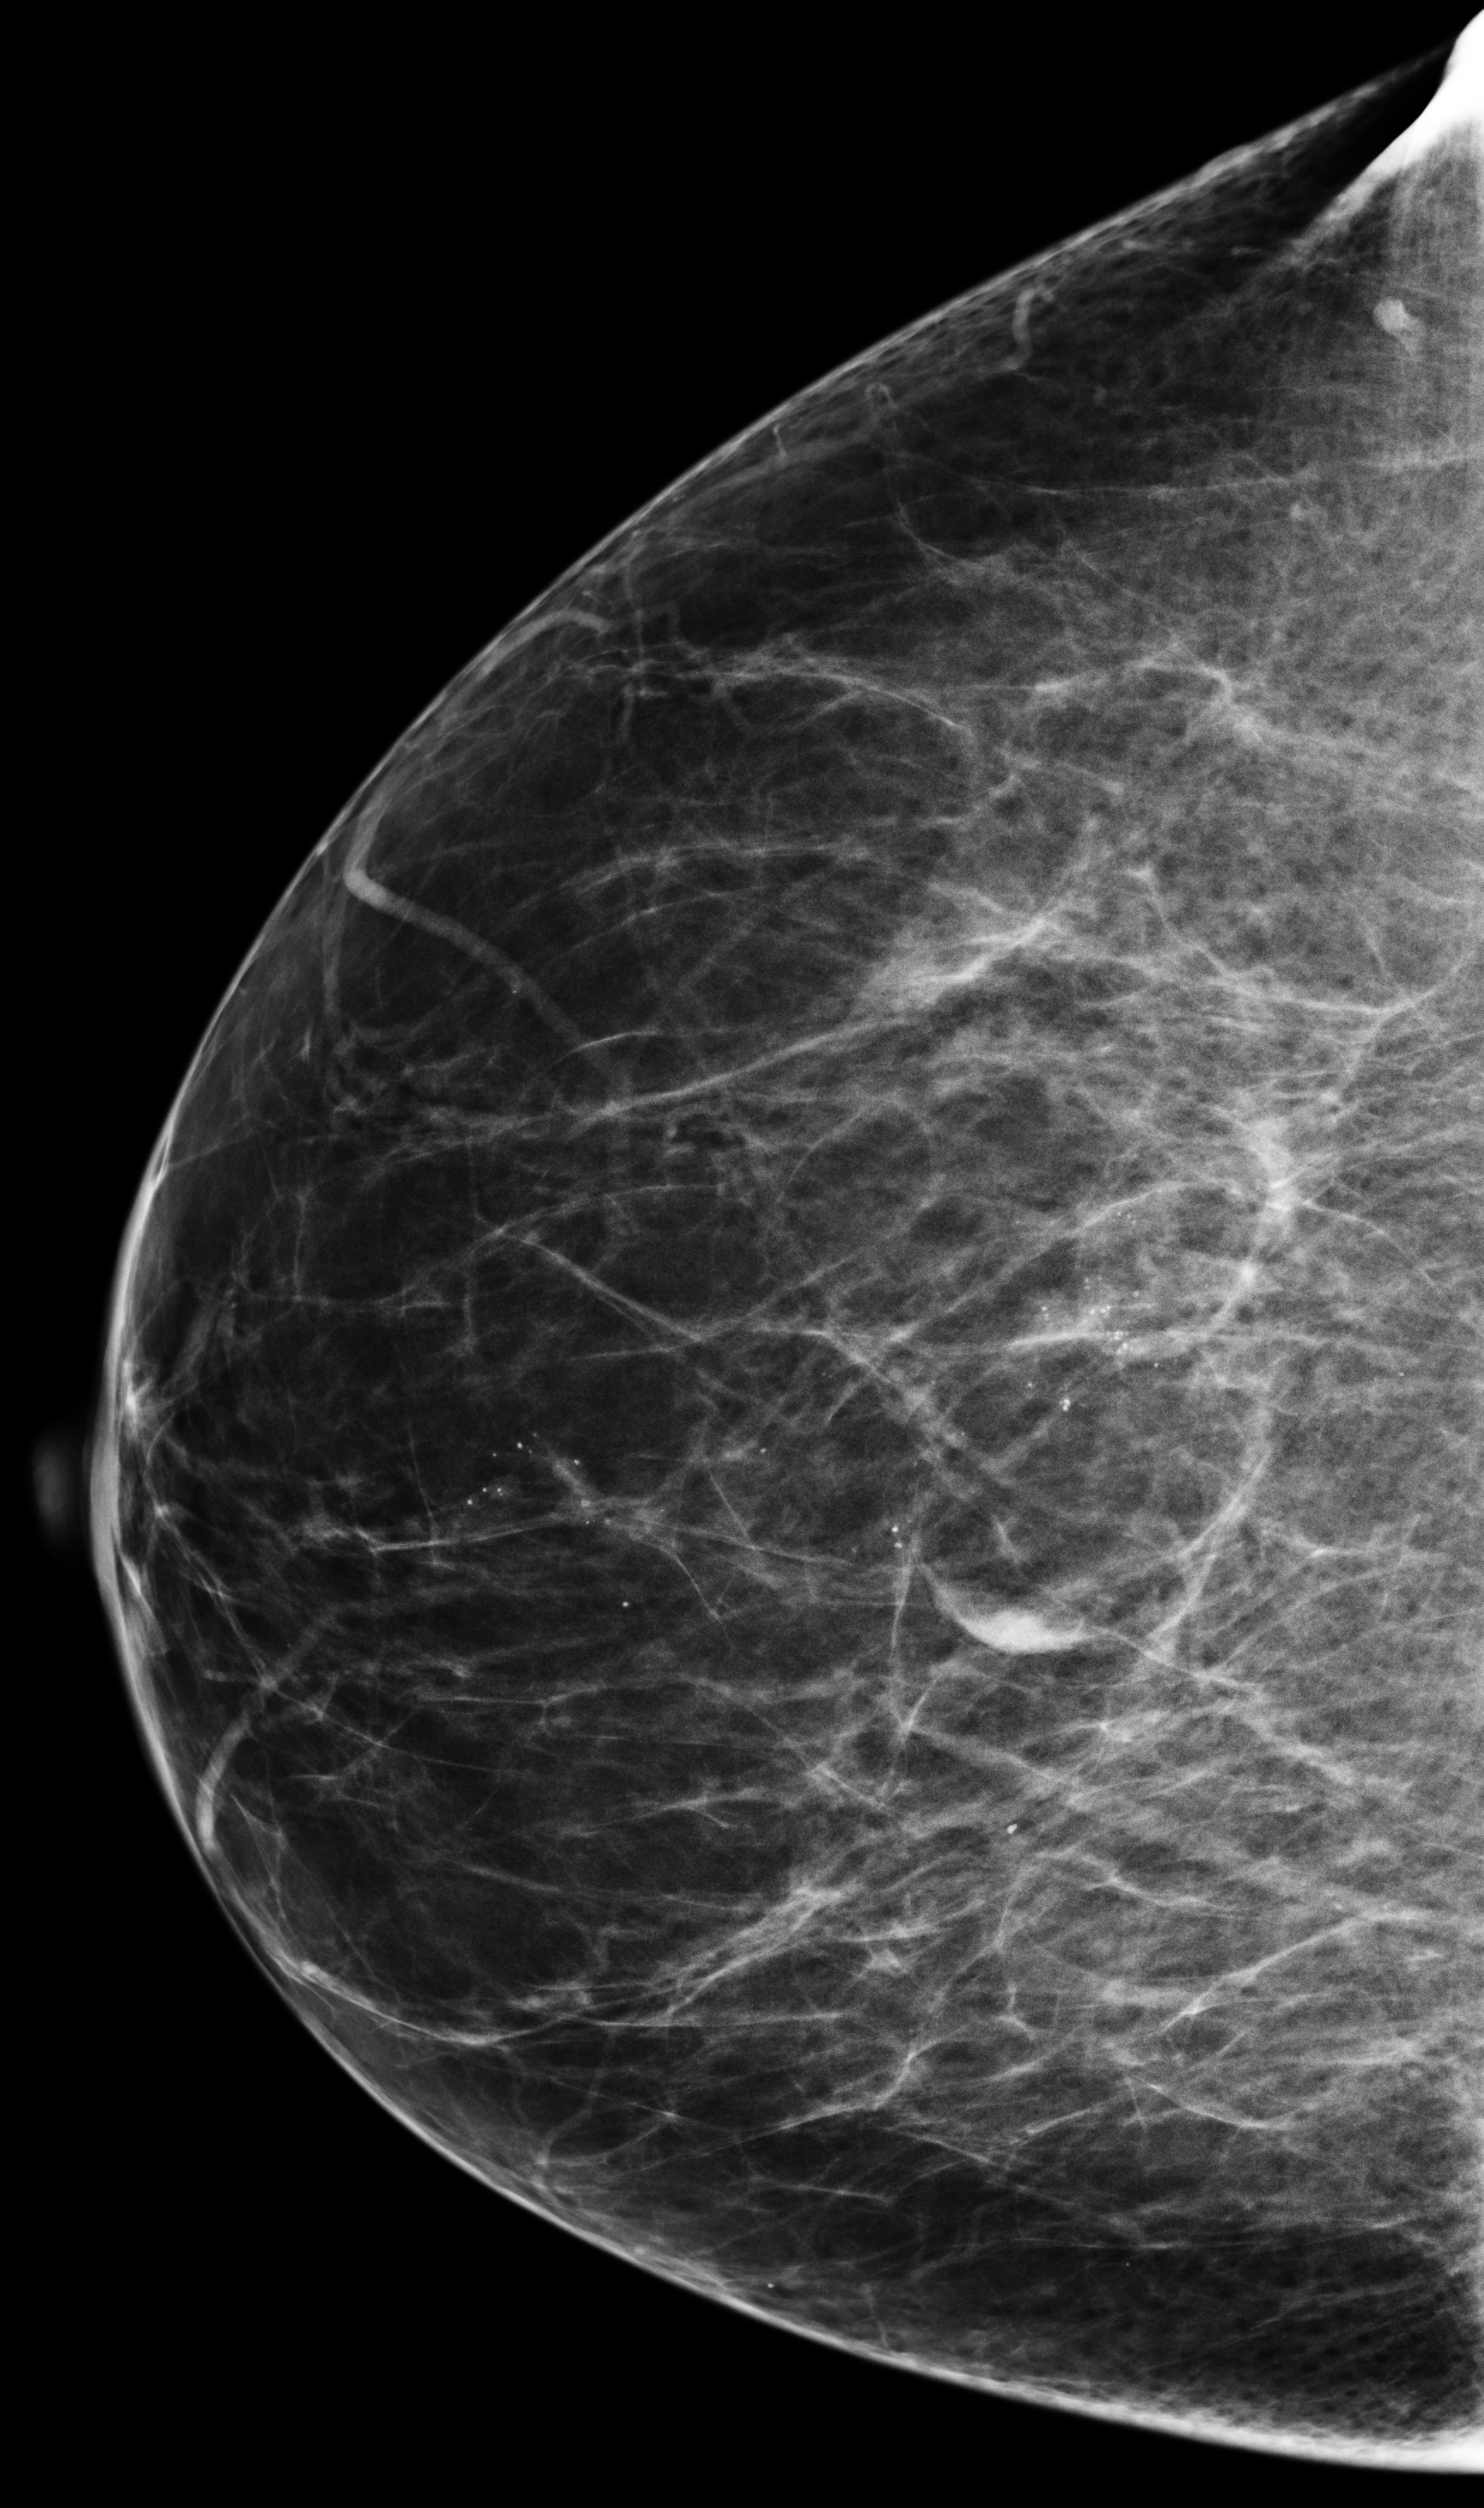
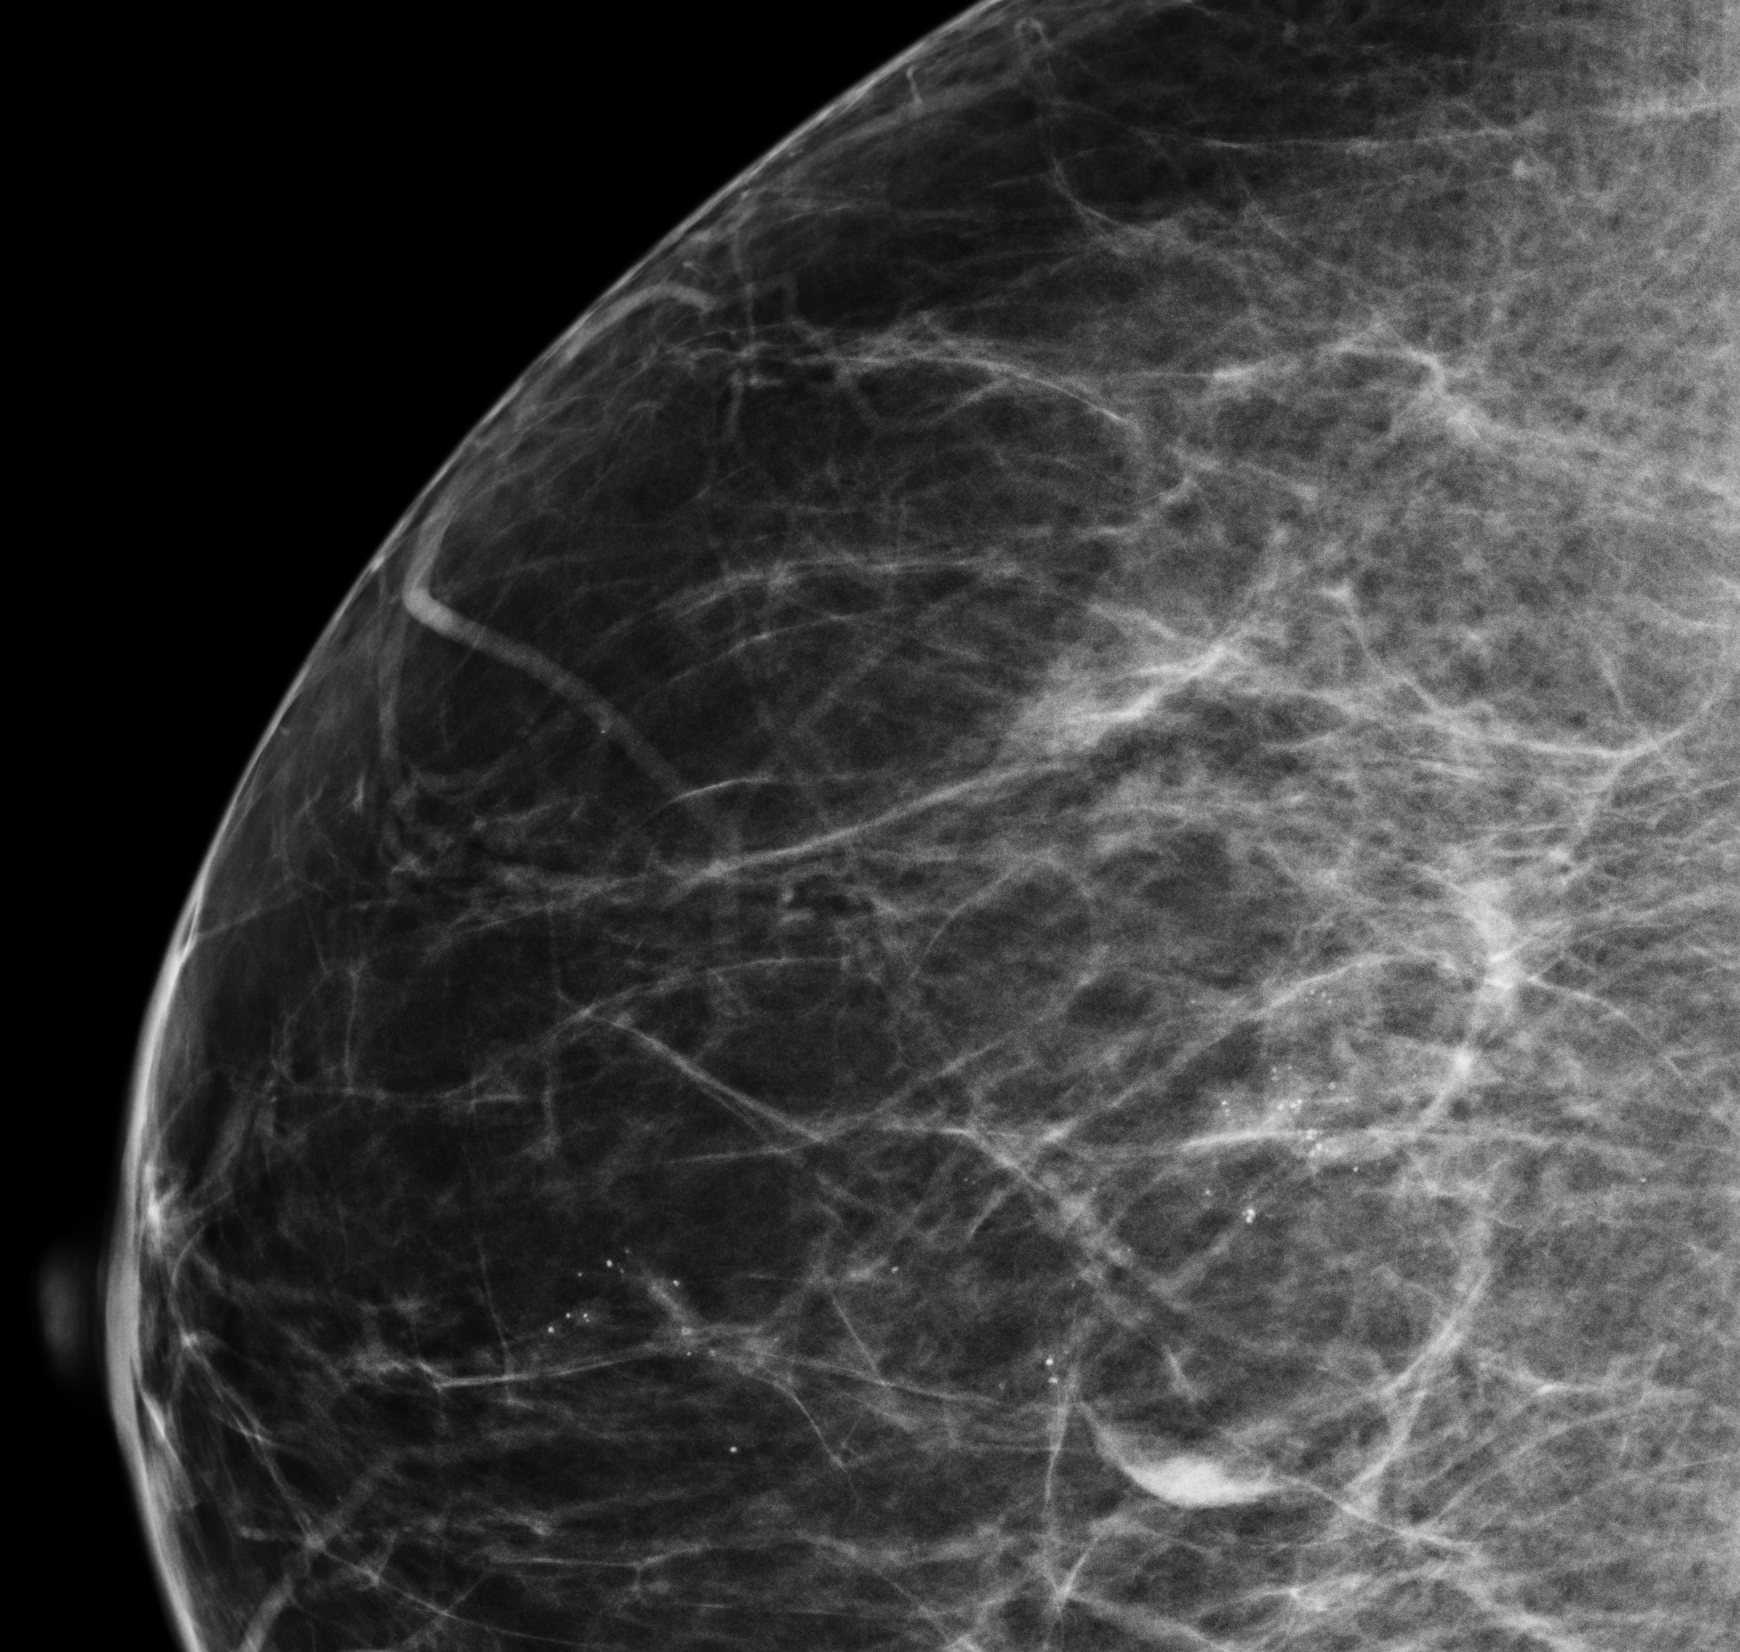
Right craniocaudal mammogram.
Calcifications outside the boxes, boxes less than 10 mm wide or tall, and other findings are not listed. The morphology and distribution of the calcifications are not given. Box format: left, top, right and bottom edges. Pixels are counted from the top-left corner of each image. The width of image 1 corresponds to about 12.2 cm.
Marked in image 1: microcalcifications, at (left=396, top=1187, right=1423, bottom=1648).
The box measures about 84 x 38 mm (width x height).
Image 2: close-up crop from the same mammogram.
The radiologists marked microcalcifications in image 2: (left=464, top=961, right=1668, bottom=1501).